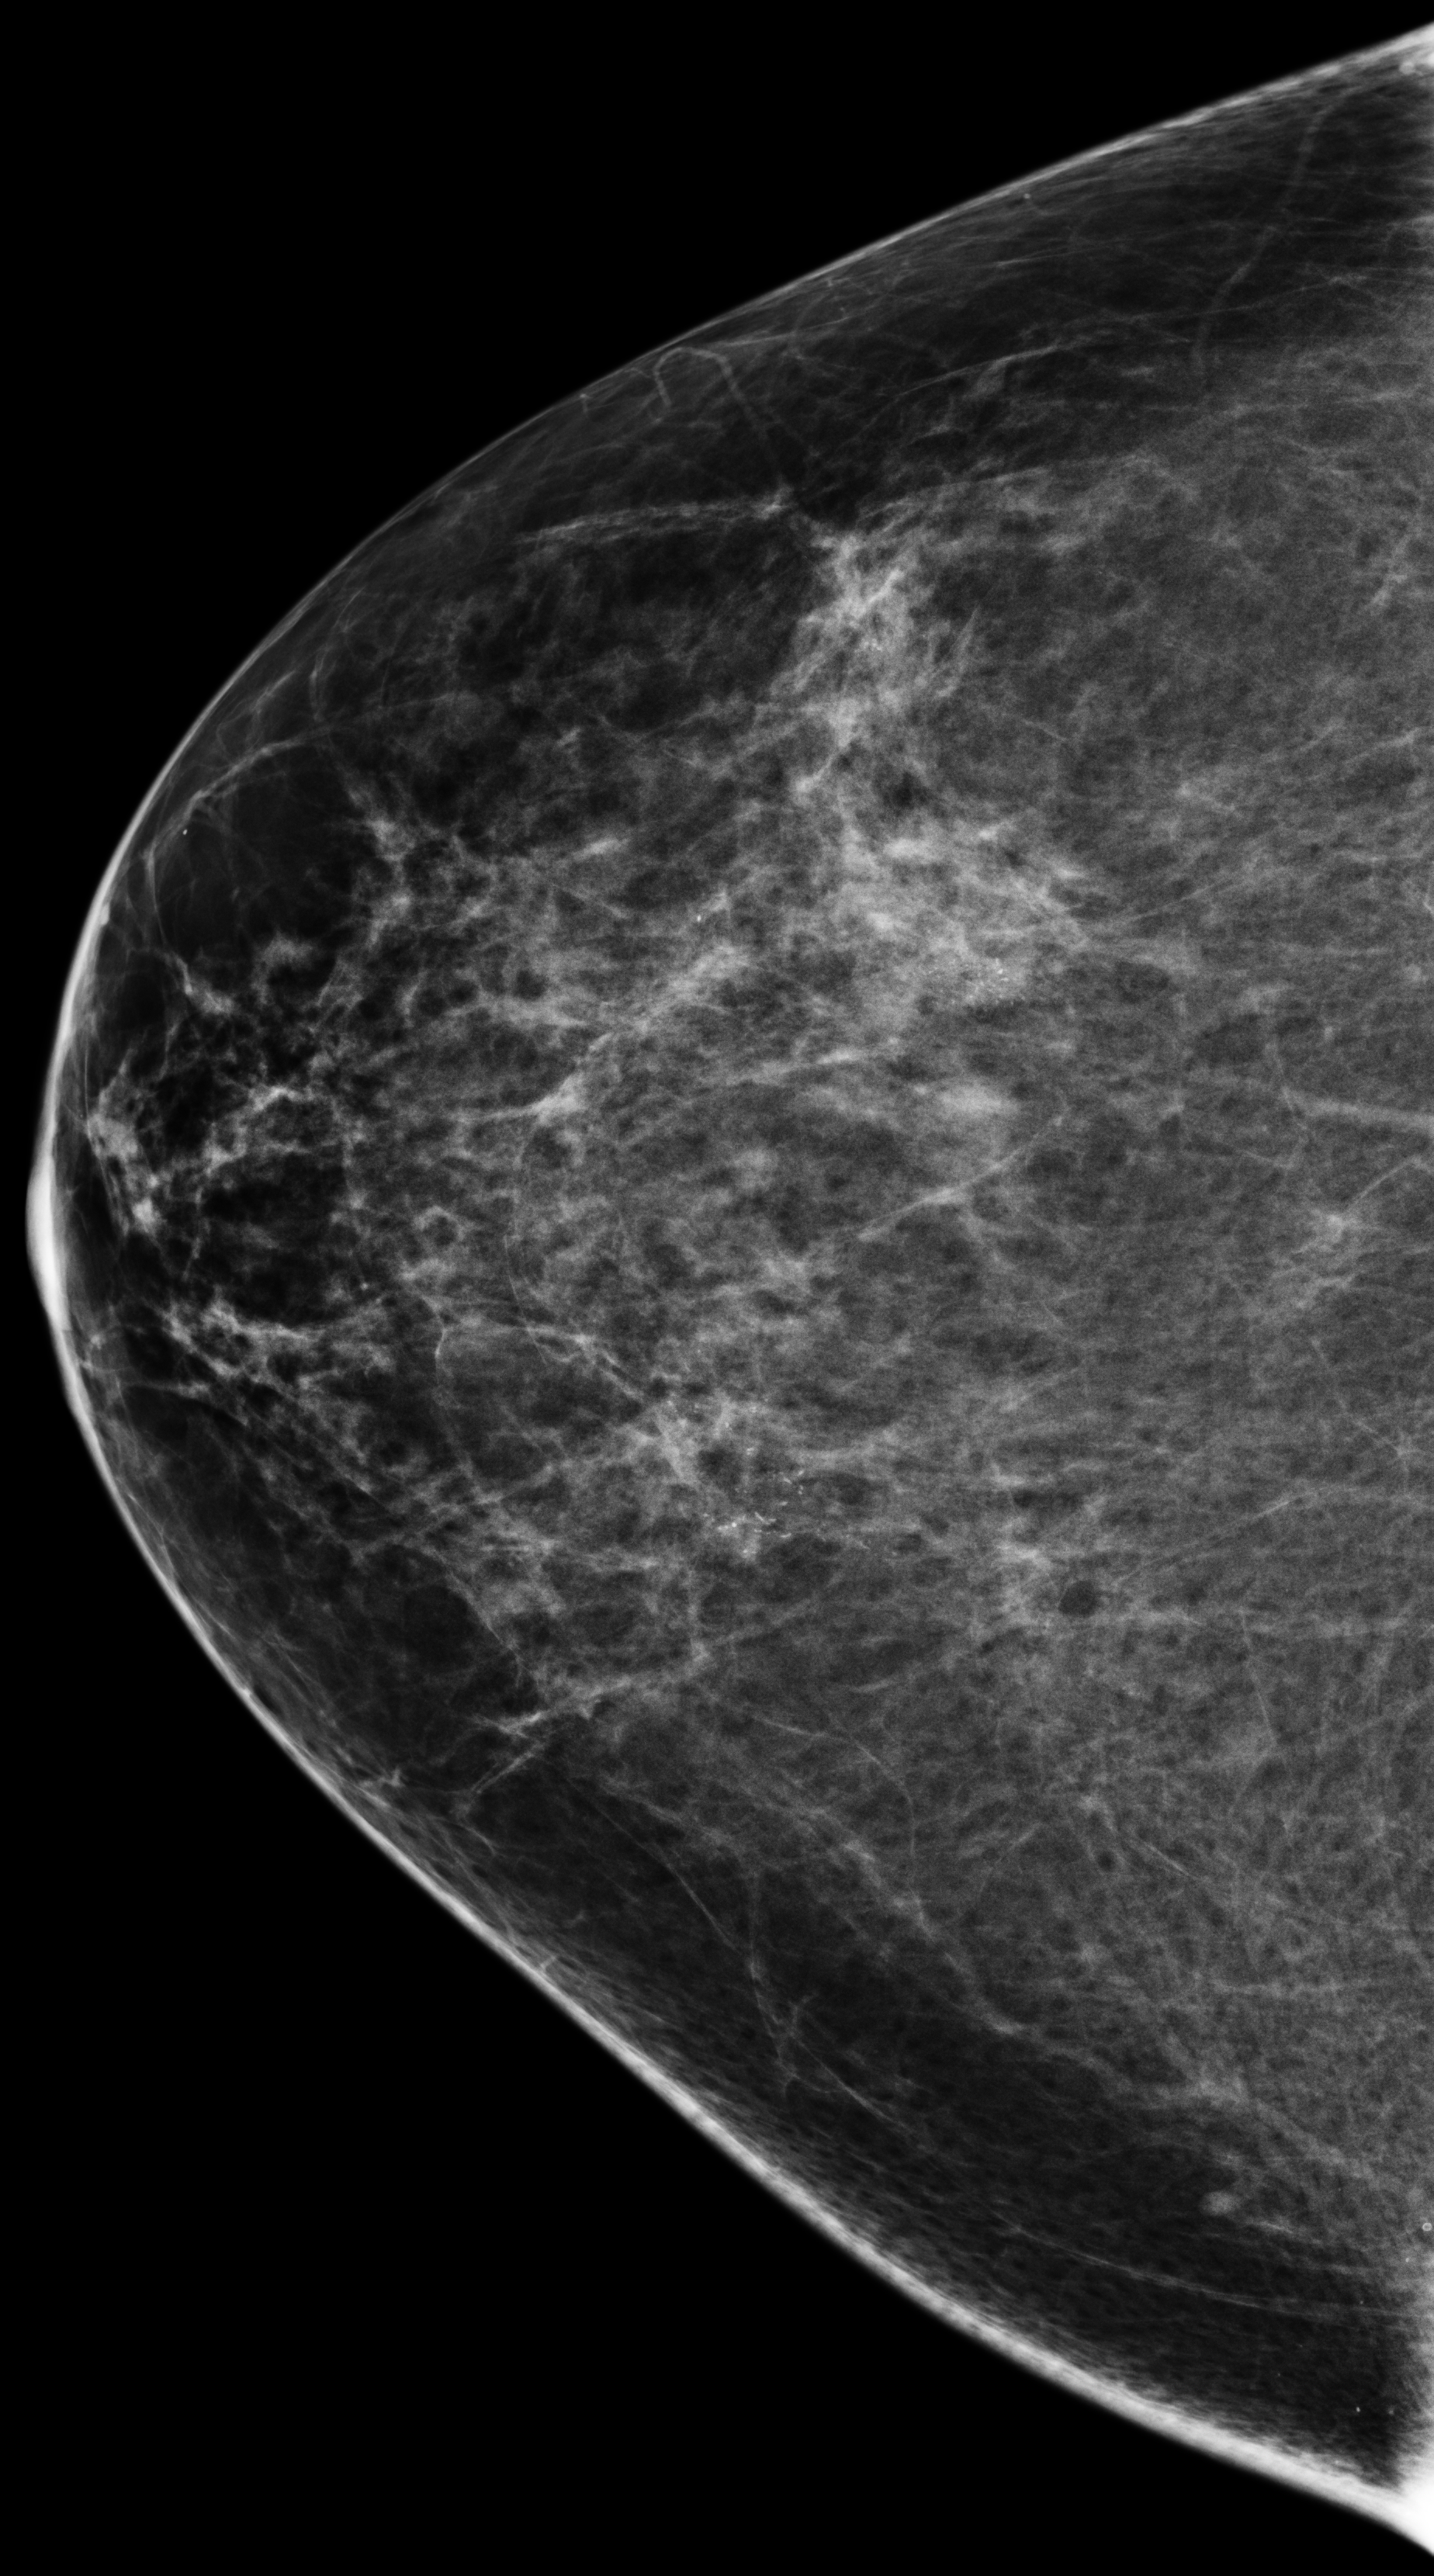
Digital mammography, right breast, craniocaudal projection.
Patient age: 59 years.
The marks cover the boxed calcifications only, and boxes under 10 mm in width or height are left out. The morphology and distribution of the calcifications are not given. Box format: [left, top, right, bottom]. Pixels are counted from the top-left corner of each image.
{"image": 1, "finding": "microcalcifications", "boxes": [[631, 1381, 876, 1582], [828, 885, 1059, 1042]]}
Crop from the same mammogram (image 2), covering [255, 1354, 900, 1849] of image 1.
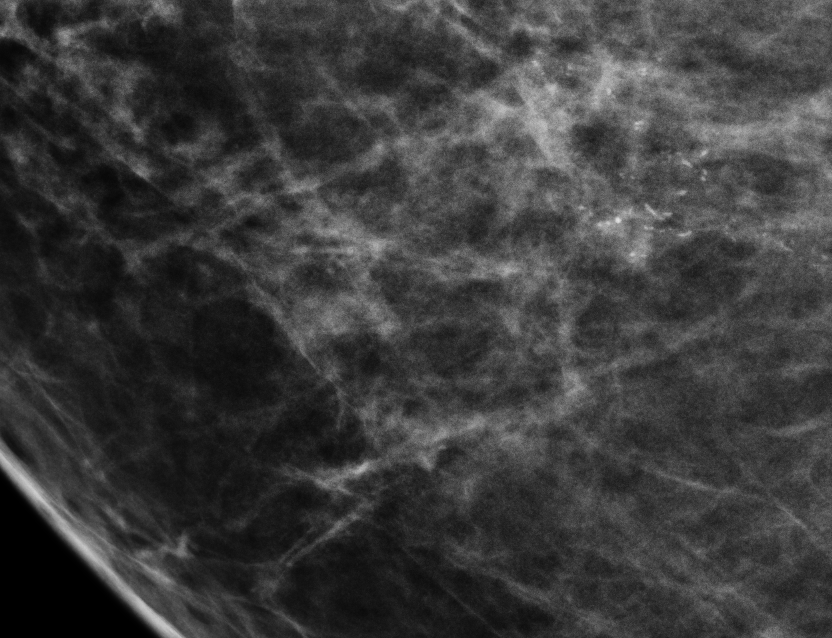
{"image": 2, "finding": "microcalcifications", "boxes": [[485, 35, 801, 294]]}
{"image": 2, "shows_boxes_of_image_1": "first"}
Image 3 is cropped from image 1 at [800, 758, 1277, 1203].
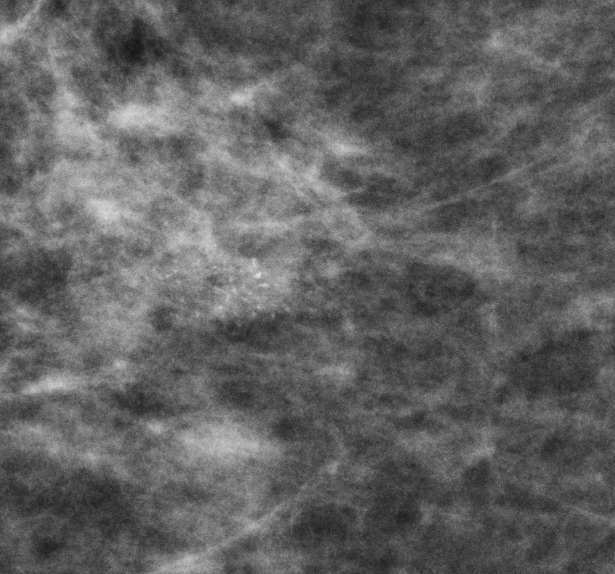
{"image": 3, "finding": "microcalcifications", "boxes": [[36, 163, 334, 366]]}
{"image": 3, "shows_boxes_of_image_1": "second"}